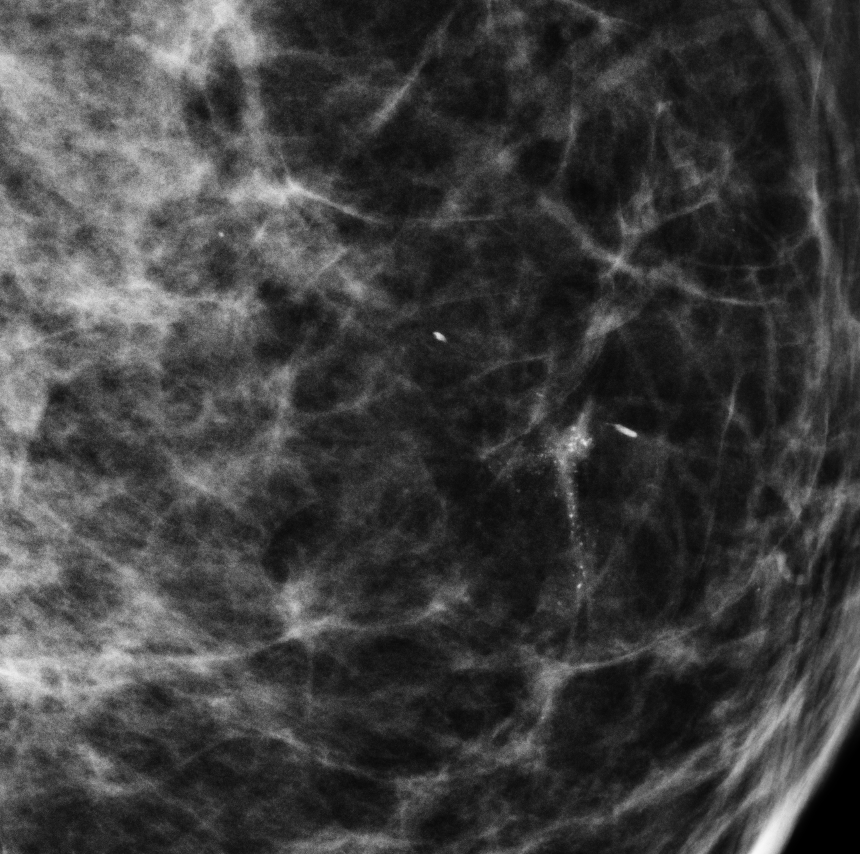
Cropped detail of a digital mammogram.
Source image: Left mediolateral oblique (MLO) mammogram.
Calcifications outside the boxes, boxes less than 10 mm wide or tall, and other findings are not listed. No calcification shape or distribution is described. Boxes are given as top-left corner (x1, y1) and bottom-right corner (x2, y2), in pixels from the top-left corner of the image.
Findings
In the image, one box marks calcifications, at (x1=459, y1=370, x2=675, y2=625).